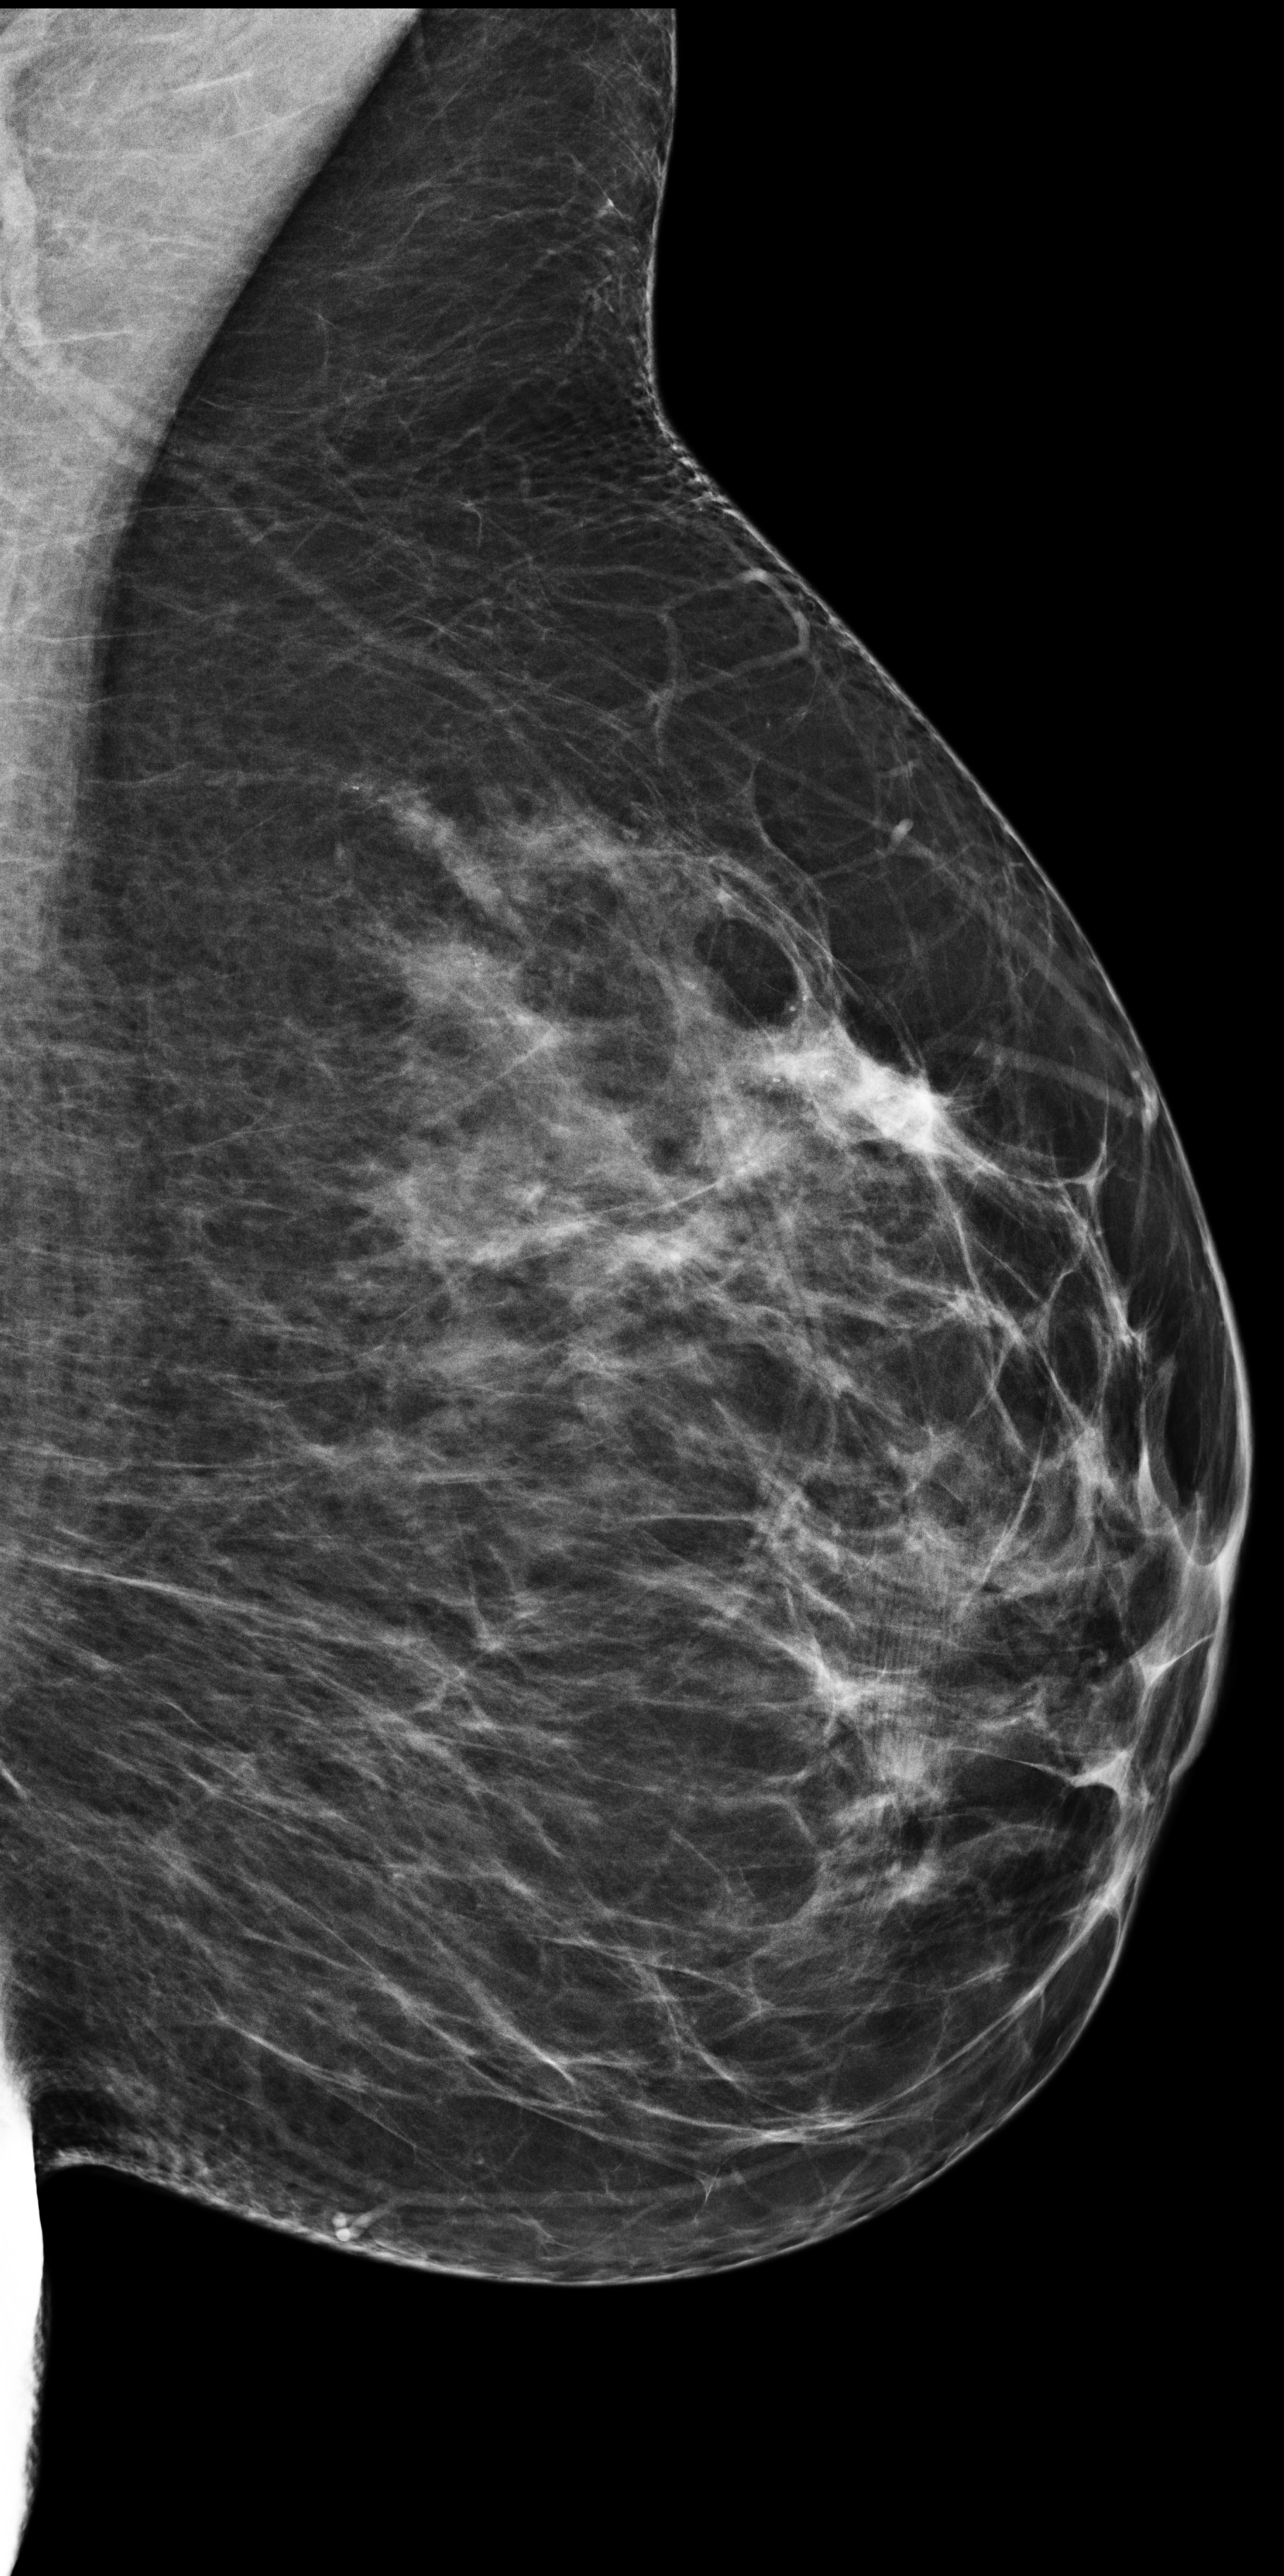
MLO view, left breast, digital mammogram.
Mammography unit: Hologic.
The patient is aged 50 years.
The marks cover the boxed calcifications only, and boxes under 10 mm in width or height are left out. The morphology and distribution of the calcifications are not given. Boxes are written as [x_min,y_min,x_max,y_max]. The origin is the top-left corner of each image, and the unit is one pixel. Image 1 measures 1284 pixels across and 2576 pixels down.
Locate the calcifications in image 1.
In image 1, one box marks calcifications, at [710,975,885,1137].
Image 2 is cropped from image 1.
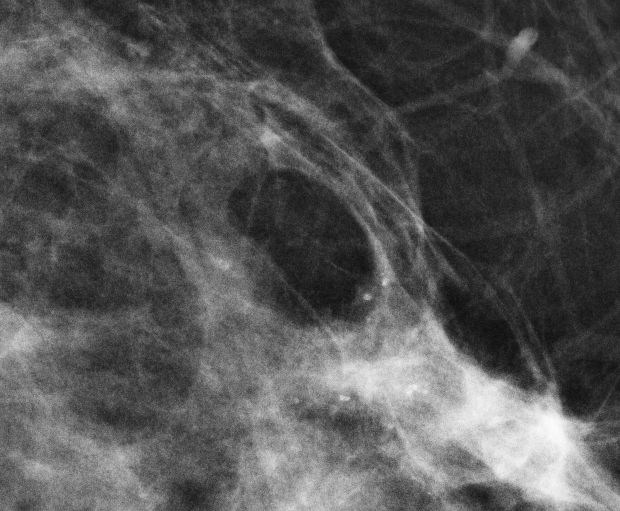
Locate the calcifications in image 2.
In image 2, the box around the marked calcifications lies at [250,249,499,479].